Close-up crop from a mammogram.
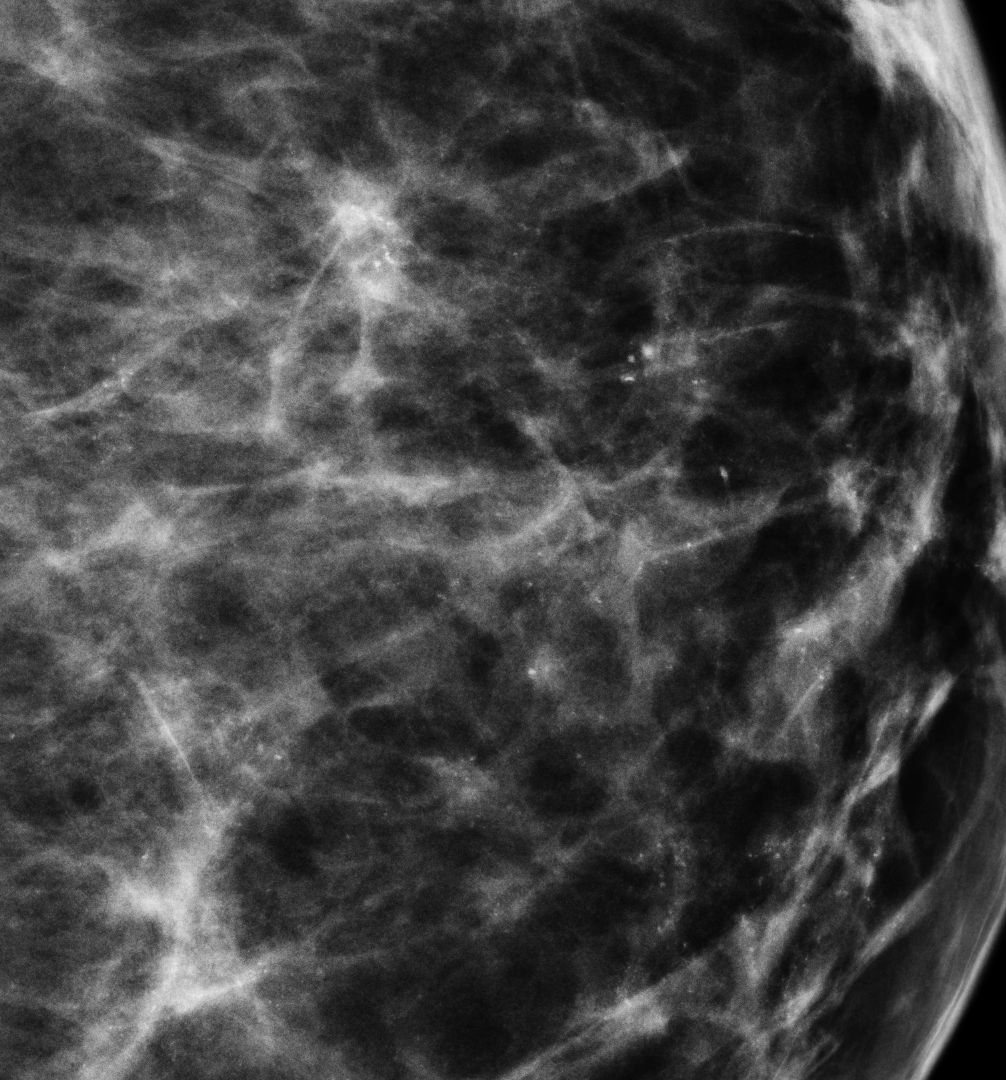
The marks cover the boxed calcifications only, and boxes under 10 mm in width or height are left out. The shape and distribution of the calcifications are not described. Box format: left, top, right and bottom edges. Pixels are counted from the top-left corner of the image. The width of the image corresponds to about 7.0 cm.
Calcifications are marked (two boxes): (left=132, top=665, right=528, bottom=886) and (left=471, top=265, right=791, bottom=585).
Size of the boxes: about 28 x 15 mm and 22 x 22 mm (width x height).